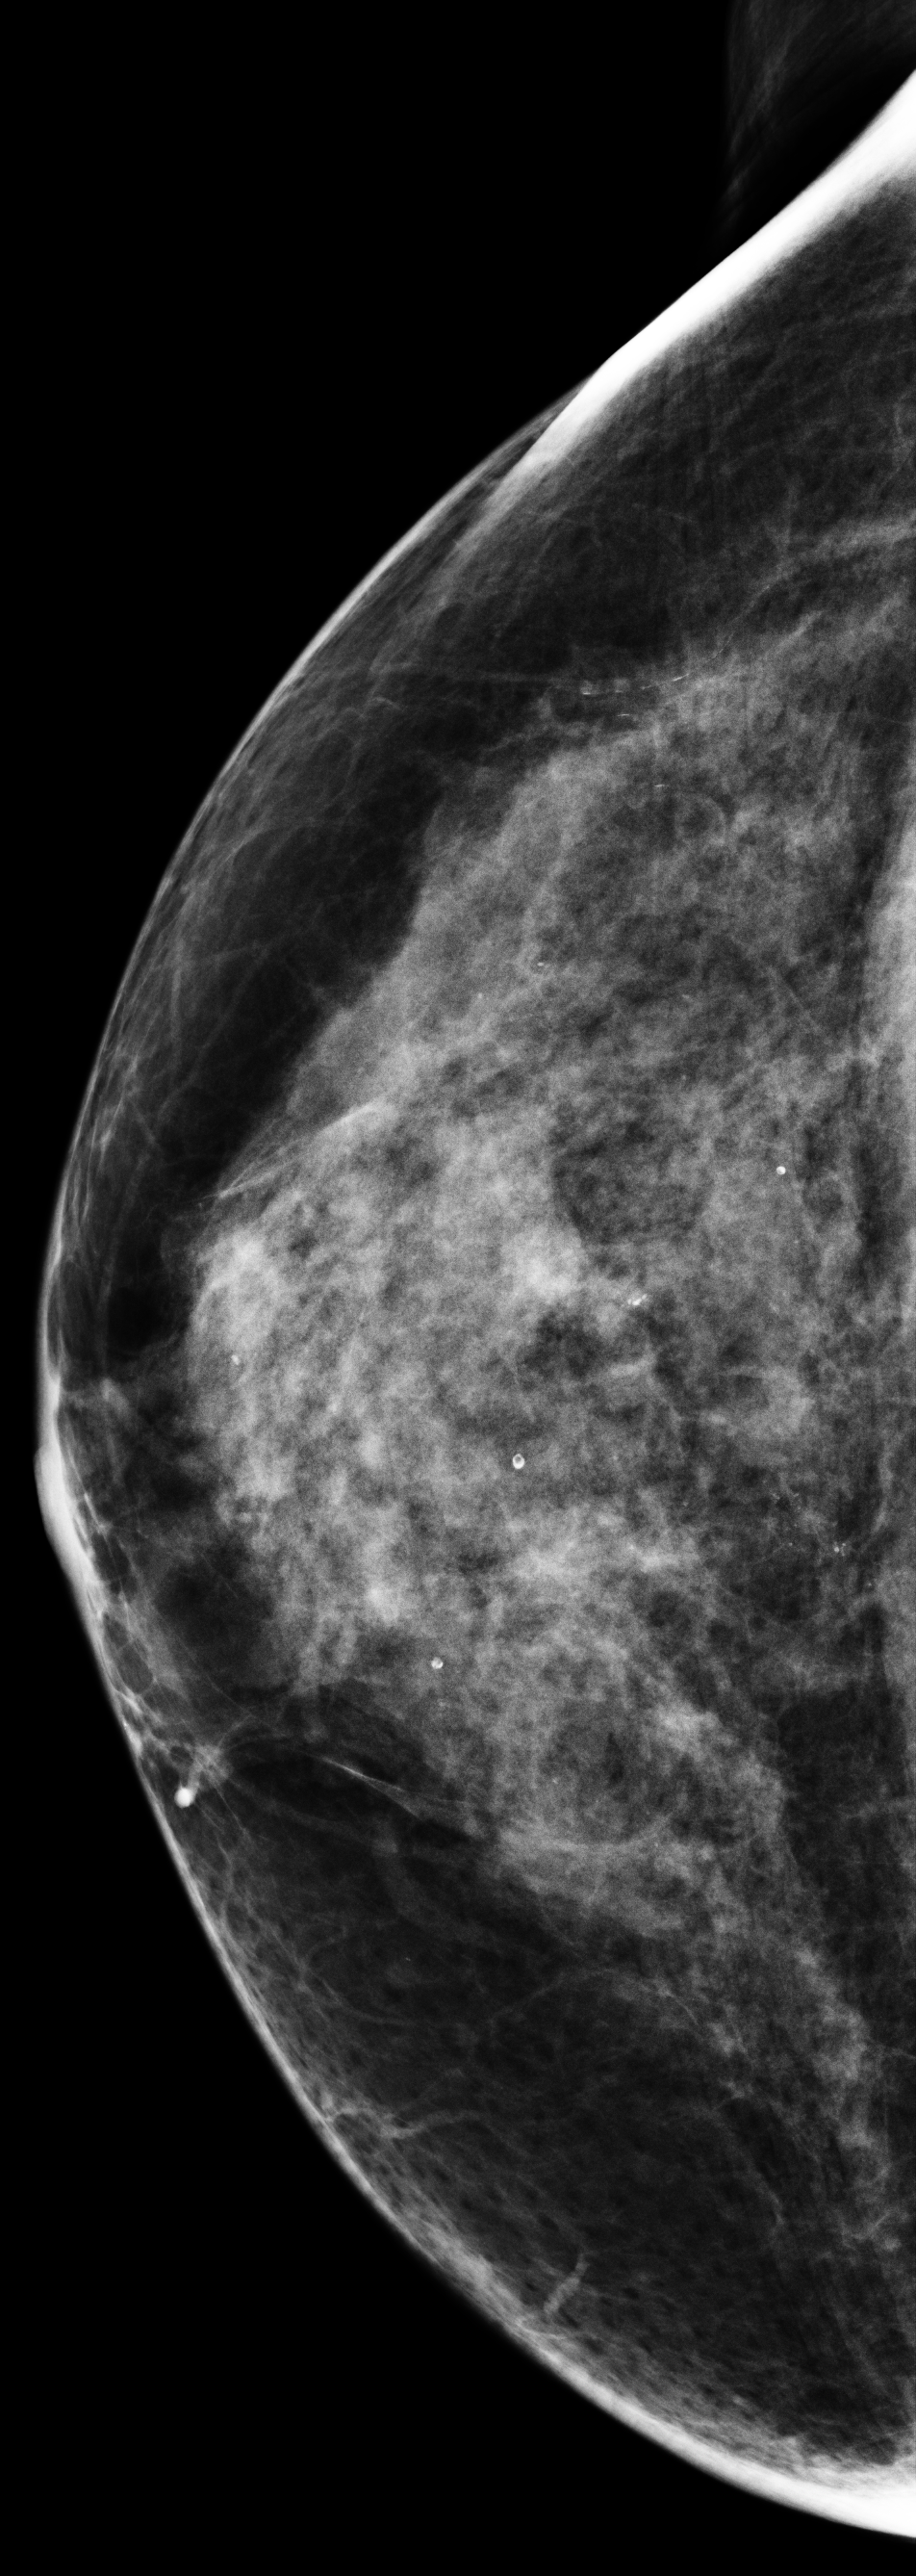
Craniocaudal view, right breast, digital mammogram.
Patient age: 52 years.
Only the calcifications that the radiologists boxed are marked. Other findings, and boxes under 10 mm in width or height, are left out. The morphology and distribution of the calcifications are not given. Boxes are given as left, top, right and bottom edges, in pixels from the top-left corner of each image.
In image 1, one box marks microcalcifications, at {"left": 700, "top": 1418, "right": 904, "bottom": 1622}.
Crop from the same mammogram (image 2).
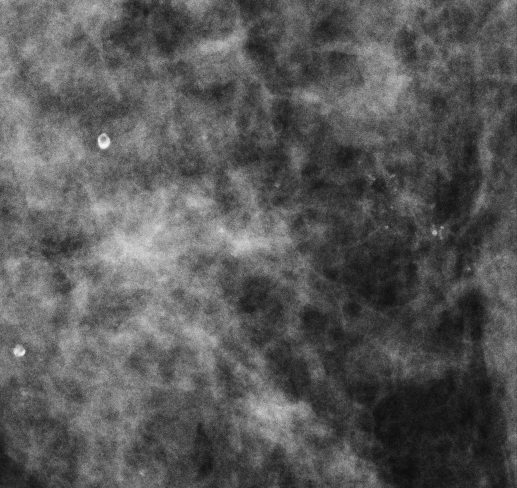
The marked calcifications lie within {"left": 293, "top": 96, "right": 505, "bottom": 308} in image 2.